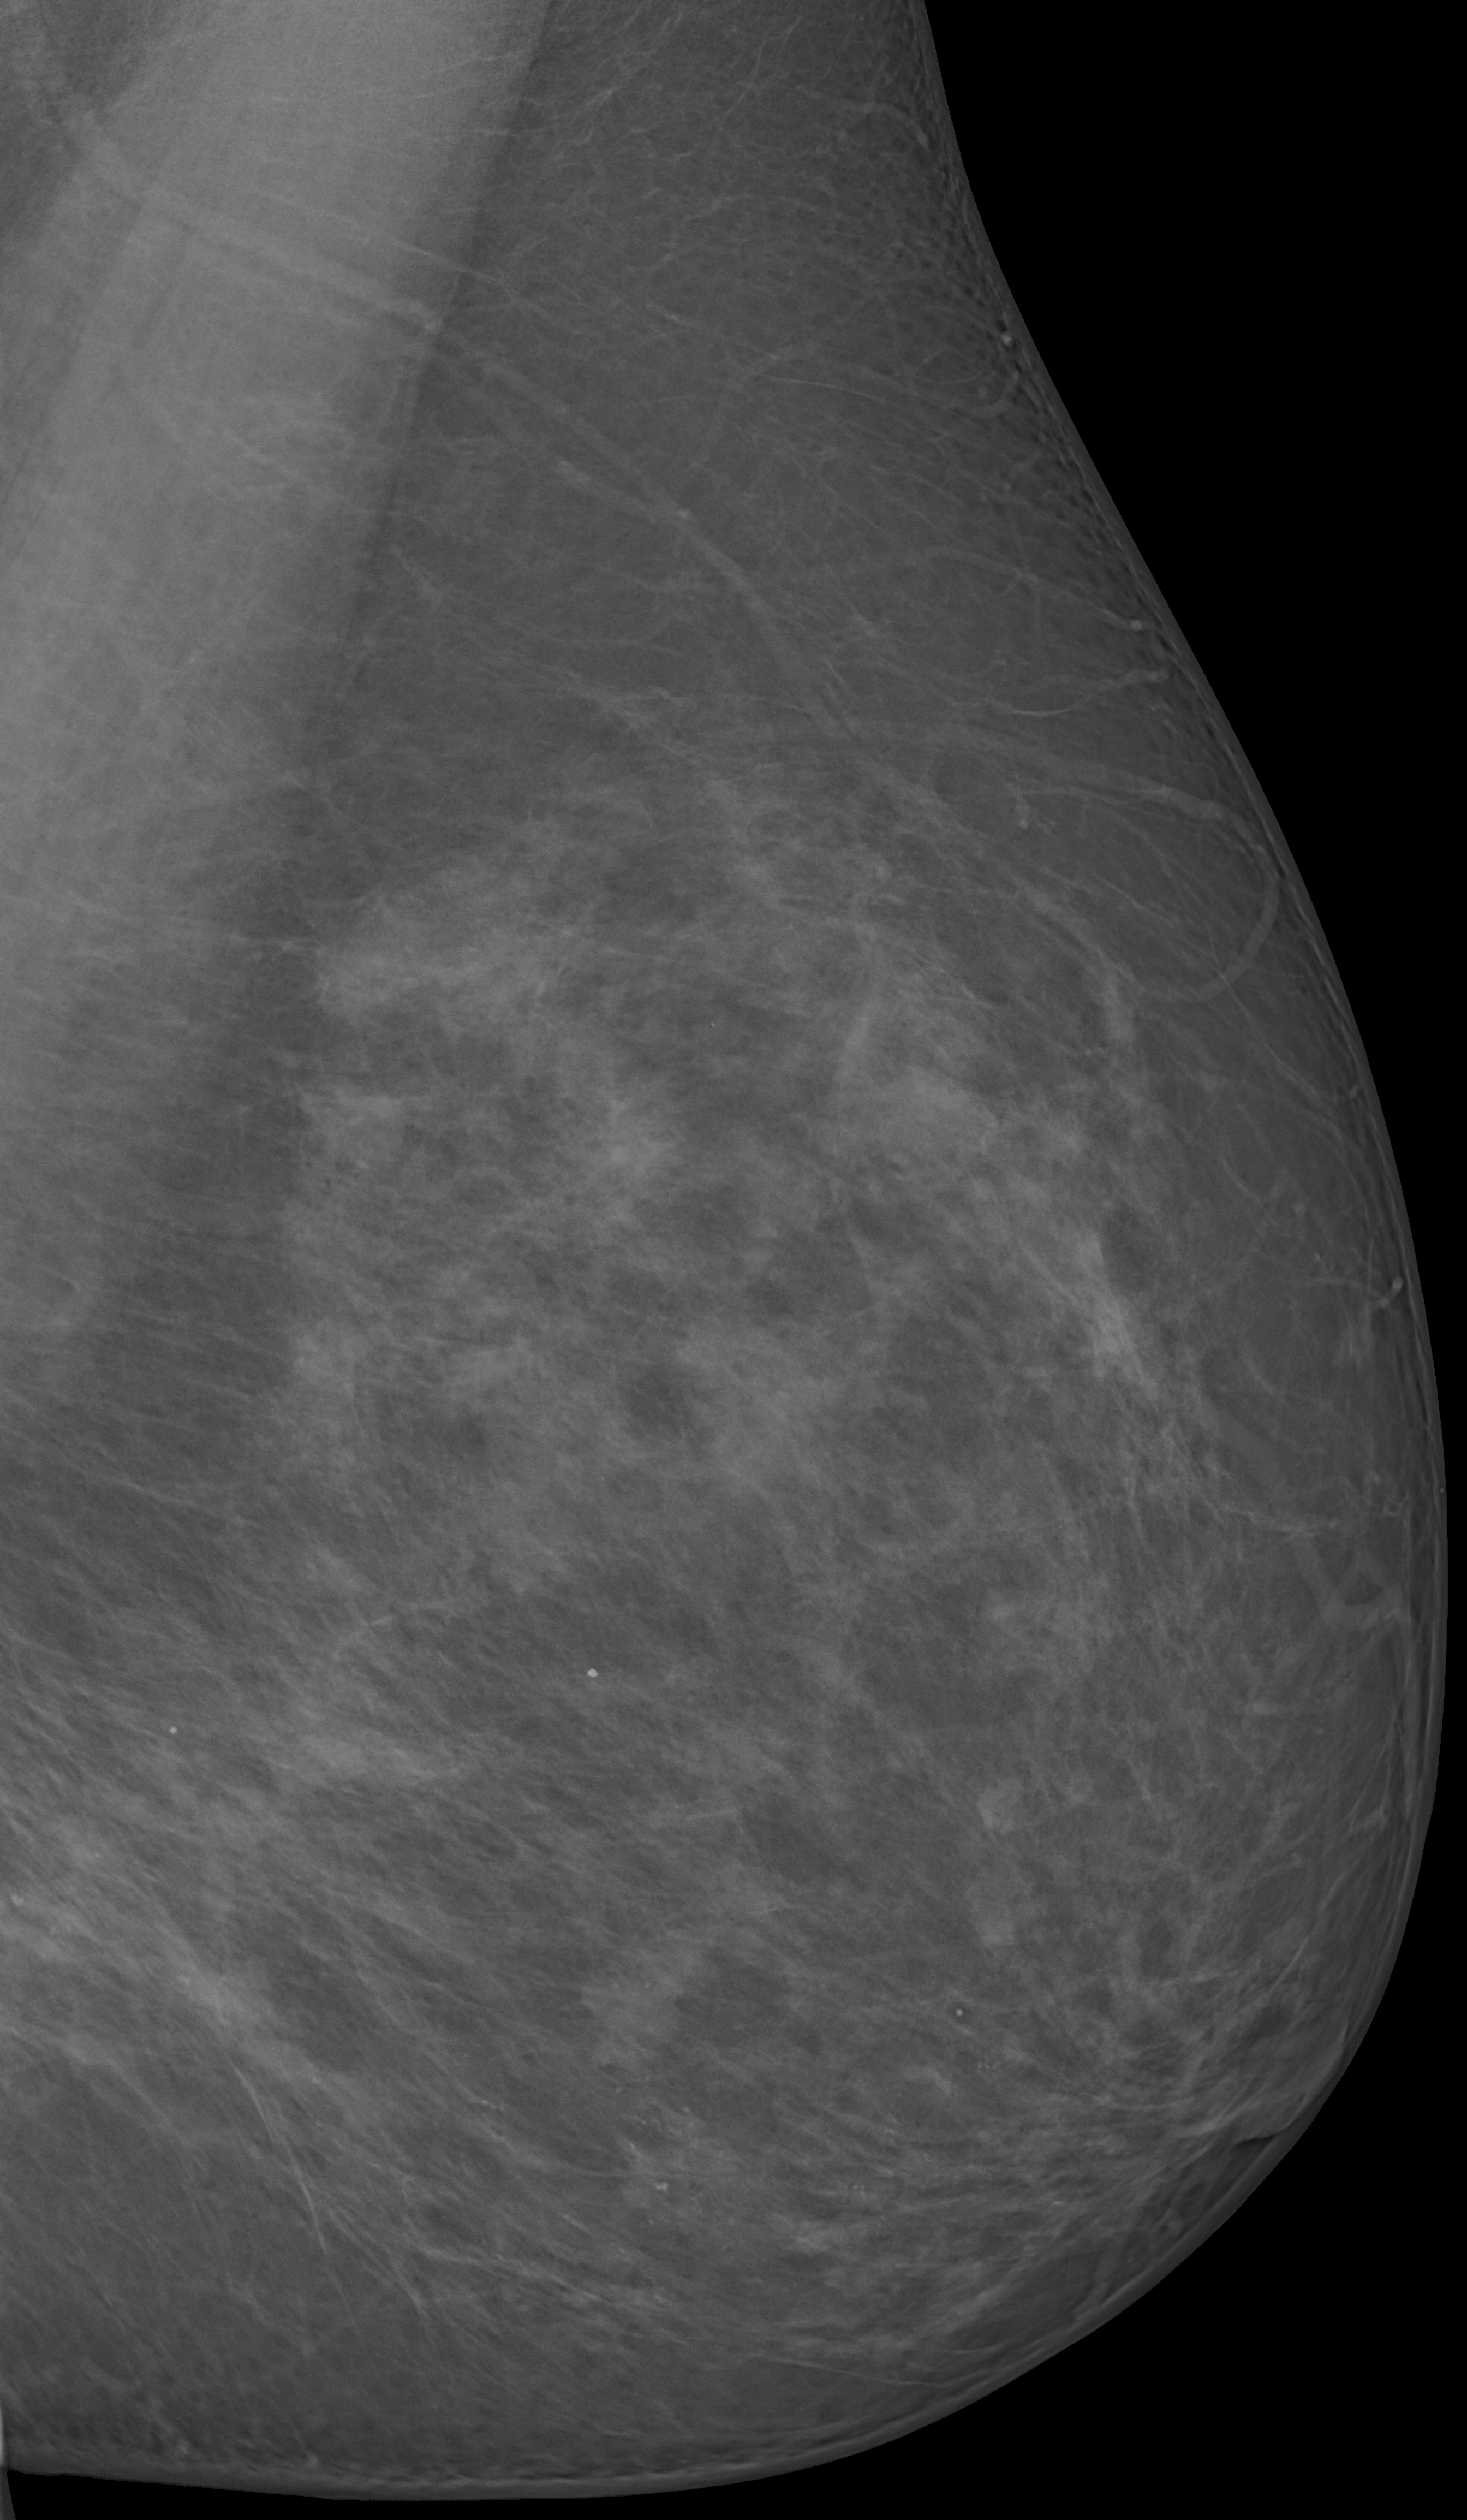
Mediolateral oblique view, left breast, digital mammogram.
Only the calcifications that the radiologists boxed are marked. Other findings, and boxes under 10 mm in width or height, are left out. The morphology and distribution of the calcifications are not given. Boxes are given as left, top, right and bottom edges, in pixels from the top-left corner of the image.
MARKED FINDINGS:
In the image, one box marks calcifications, at {"left": 131, "top": 1500, "right": 1071, "bottom": 2222}.